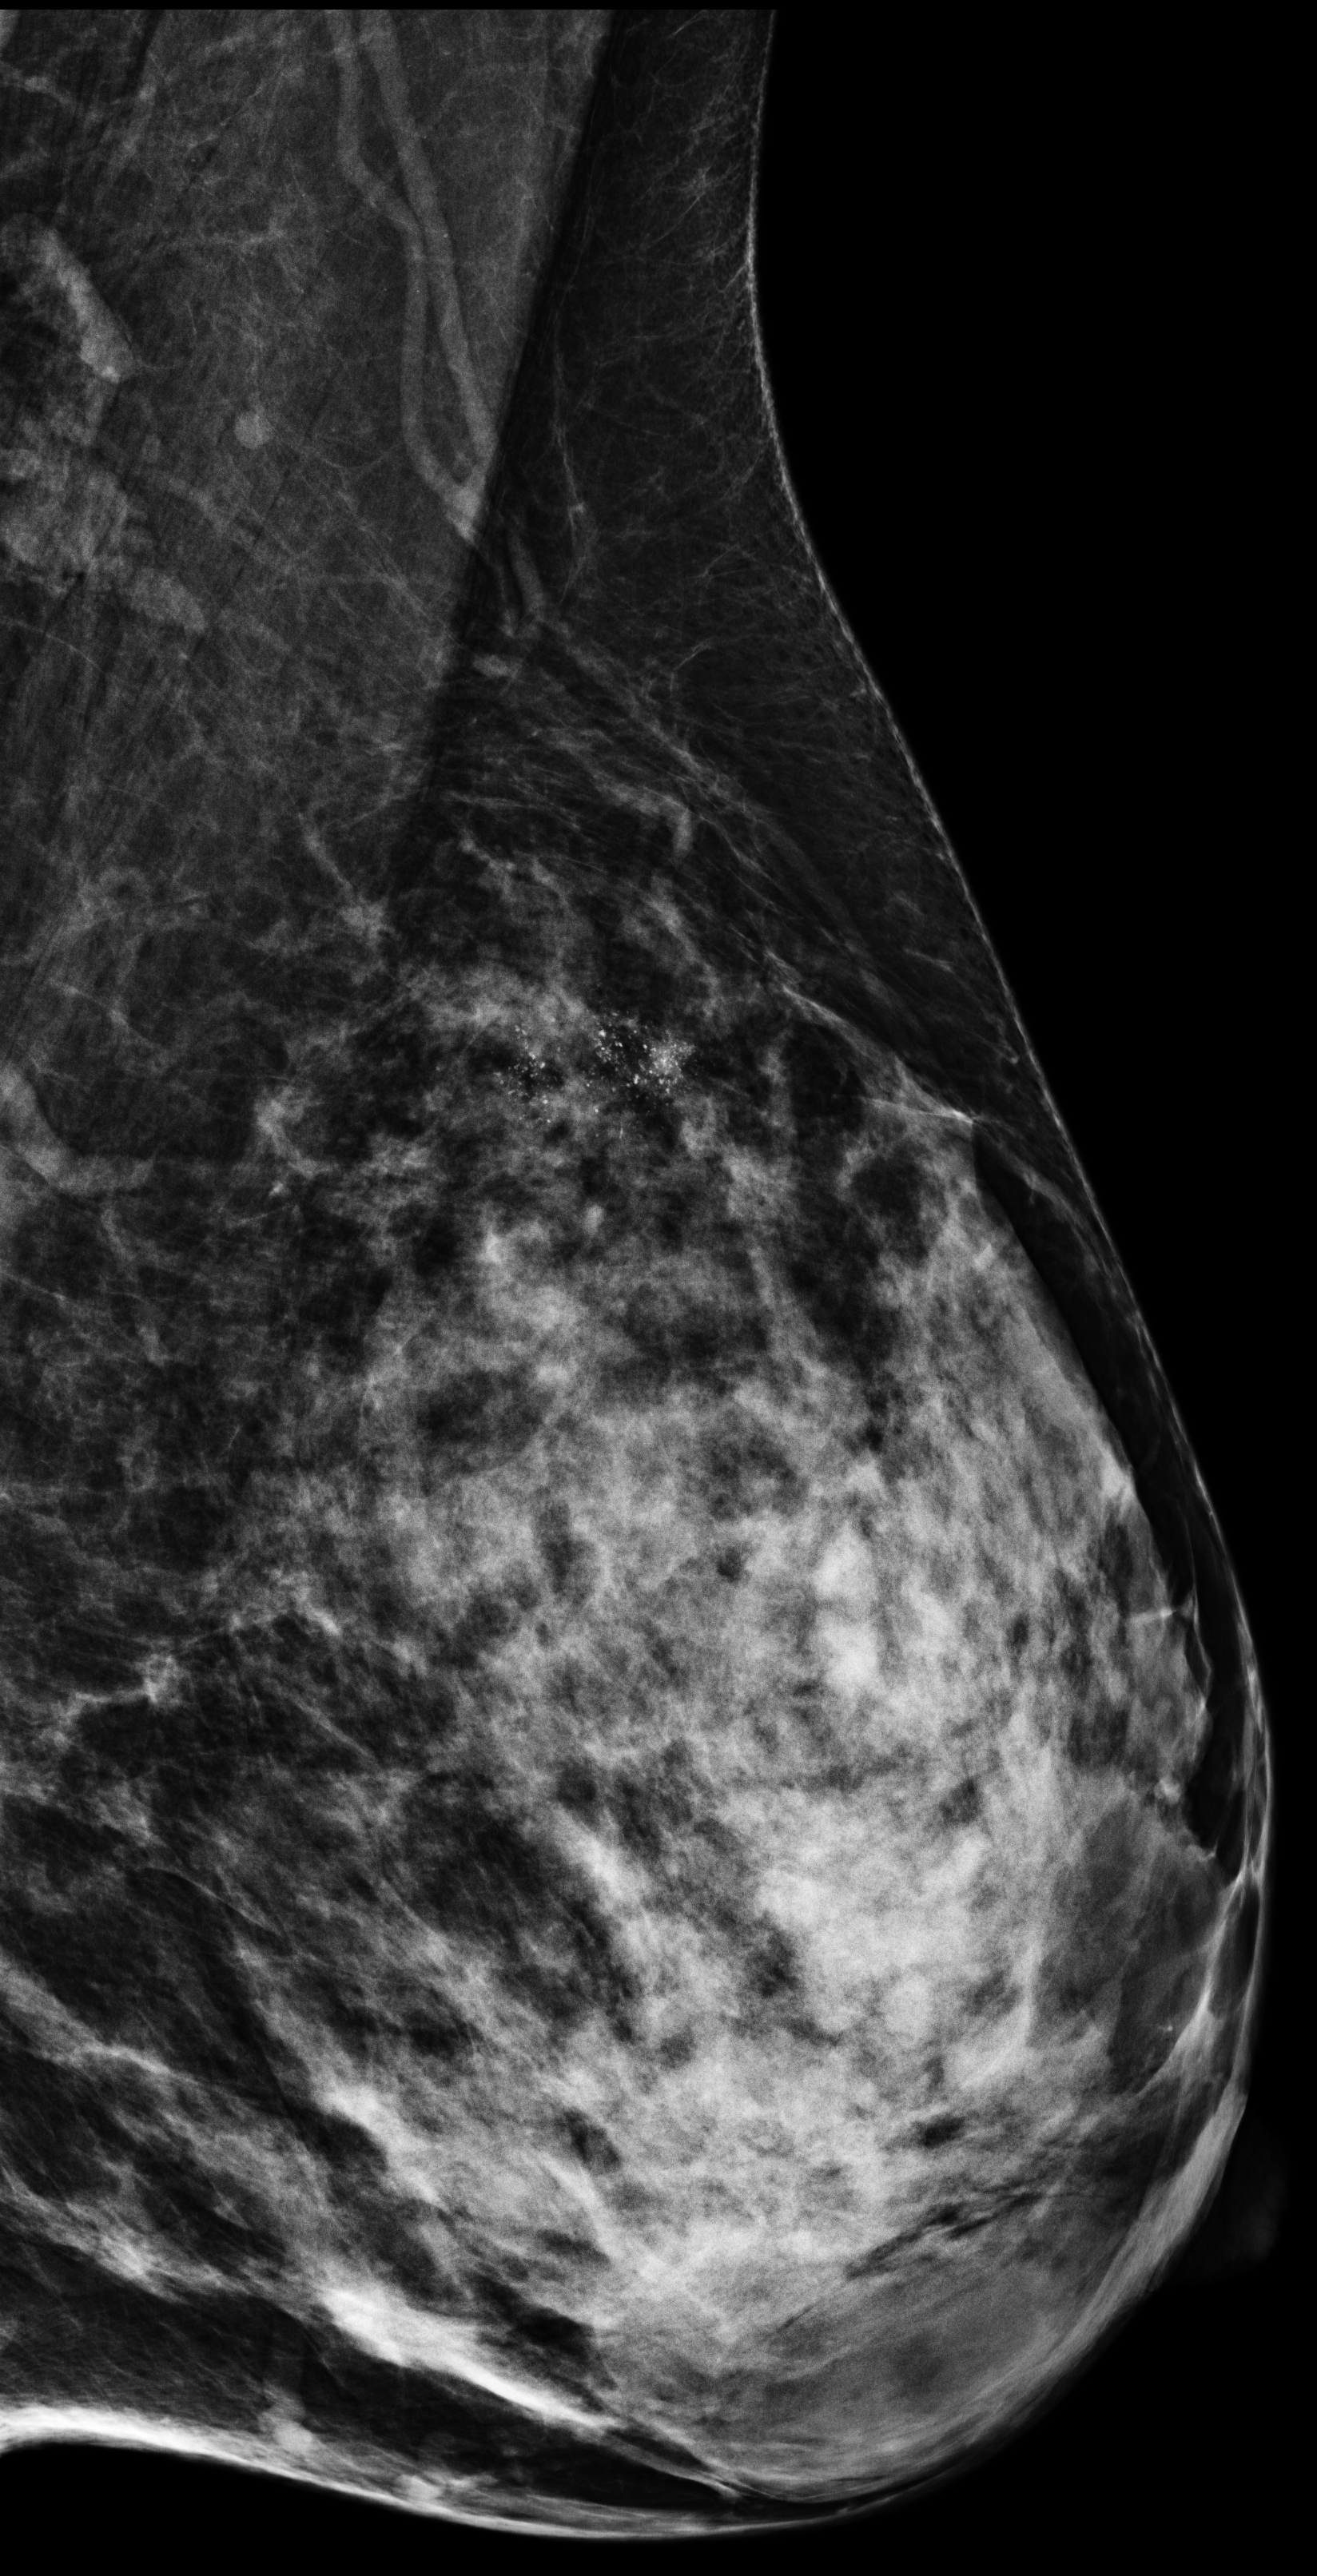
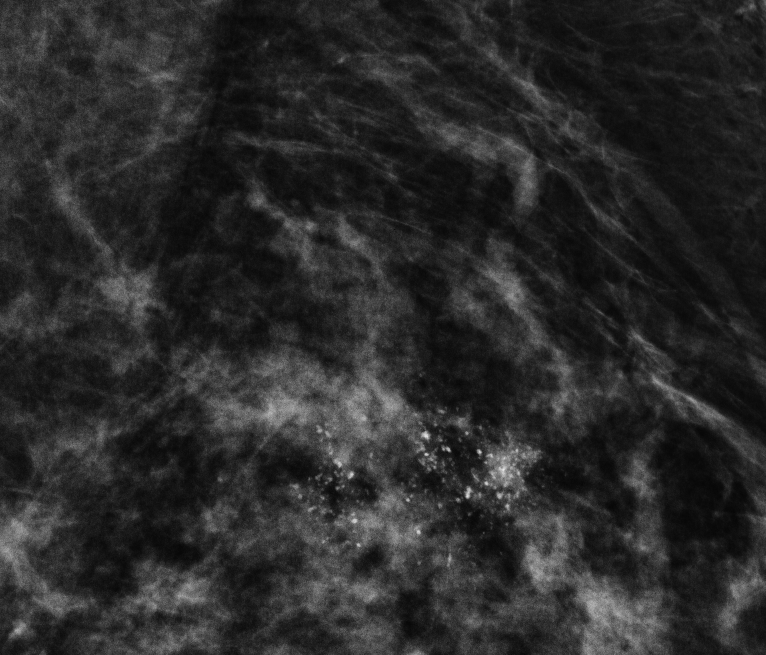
Left mediolateral oblique (MLO) mammogram.
Acquired on a Hologic unit.
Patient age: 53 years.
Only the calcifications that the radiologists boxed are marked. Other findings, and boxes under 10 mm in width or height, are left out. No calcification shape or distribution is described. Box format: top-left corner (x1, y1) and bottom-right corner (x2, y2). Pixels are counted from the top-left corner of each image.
Marked microcalcifications in image 1: {"x1": 464, "y1": 1004, "x2": 727, "y2": 1172}
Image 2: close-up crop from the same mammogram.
Marked microcalcifications in image 2: {"x1": 253, "y1": 399, "x2": 582, "y2": 609}